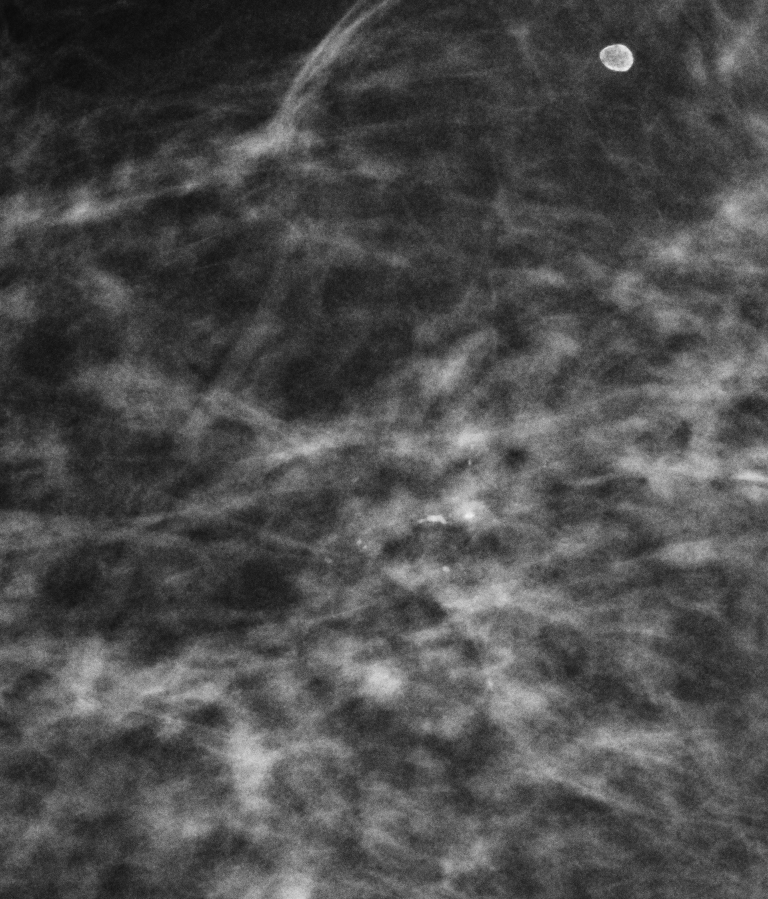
This image is cropped from a mammogram.
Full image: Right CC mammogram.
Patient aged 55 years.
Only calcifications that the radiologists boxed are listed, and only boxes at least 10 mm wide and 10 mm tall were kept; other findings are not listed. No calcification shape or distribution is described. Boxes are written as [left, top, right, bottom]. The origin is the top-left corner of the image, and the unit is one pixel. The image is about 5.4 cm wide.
The radiologists marked calcifications: [321, 435, 533, 720].
Size of the box: about 15 x 20 mm (width x height).